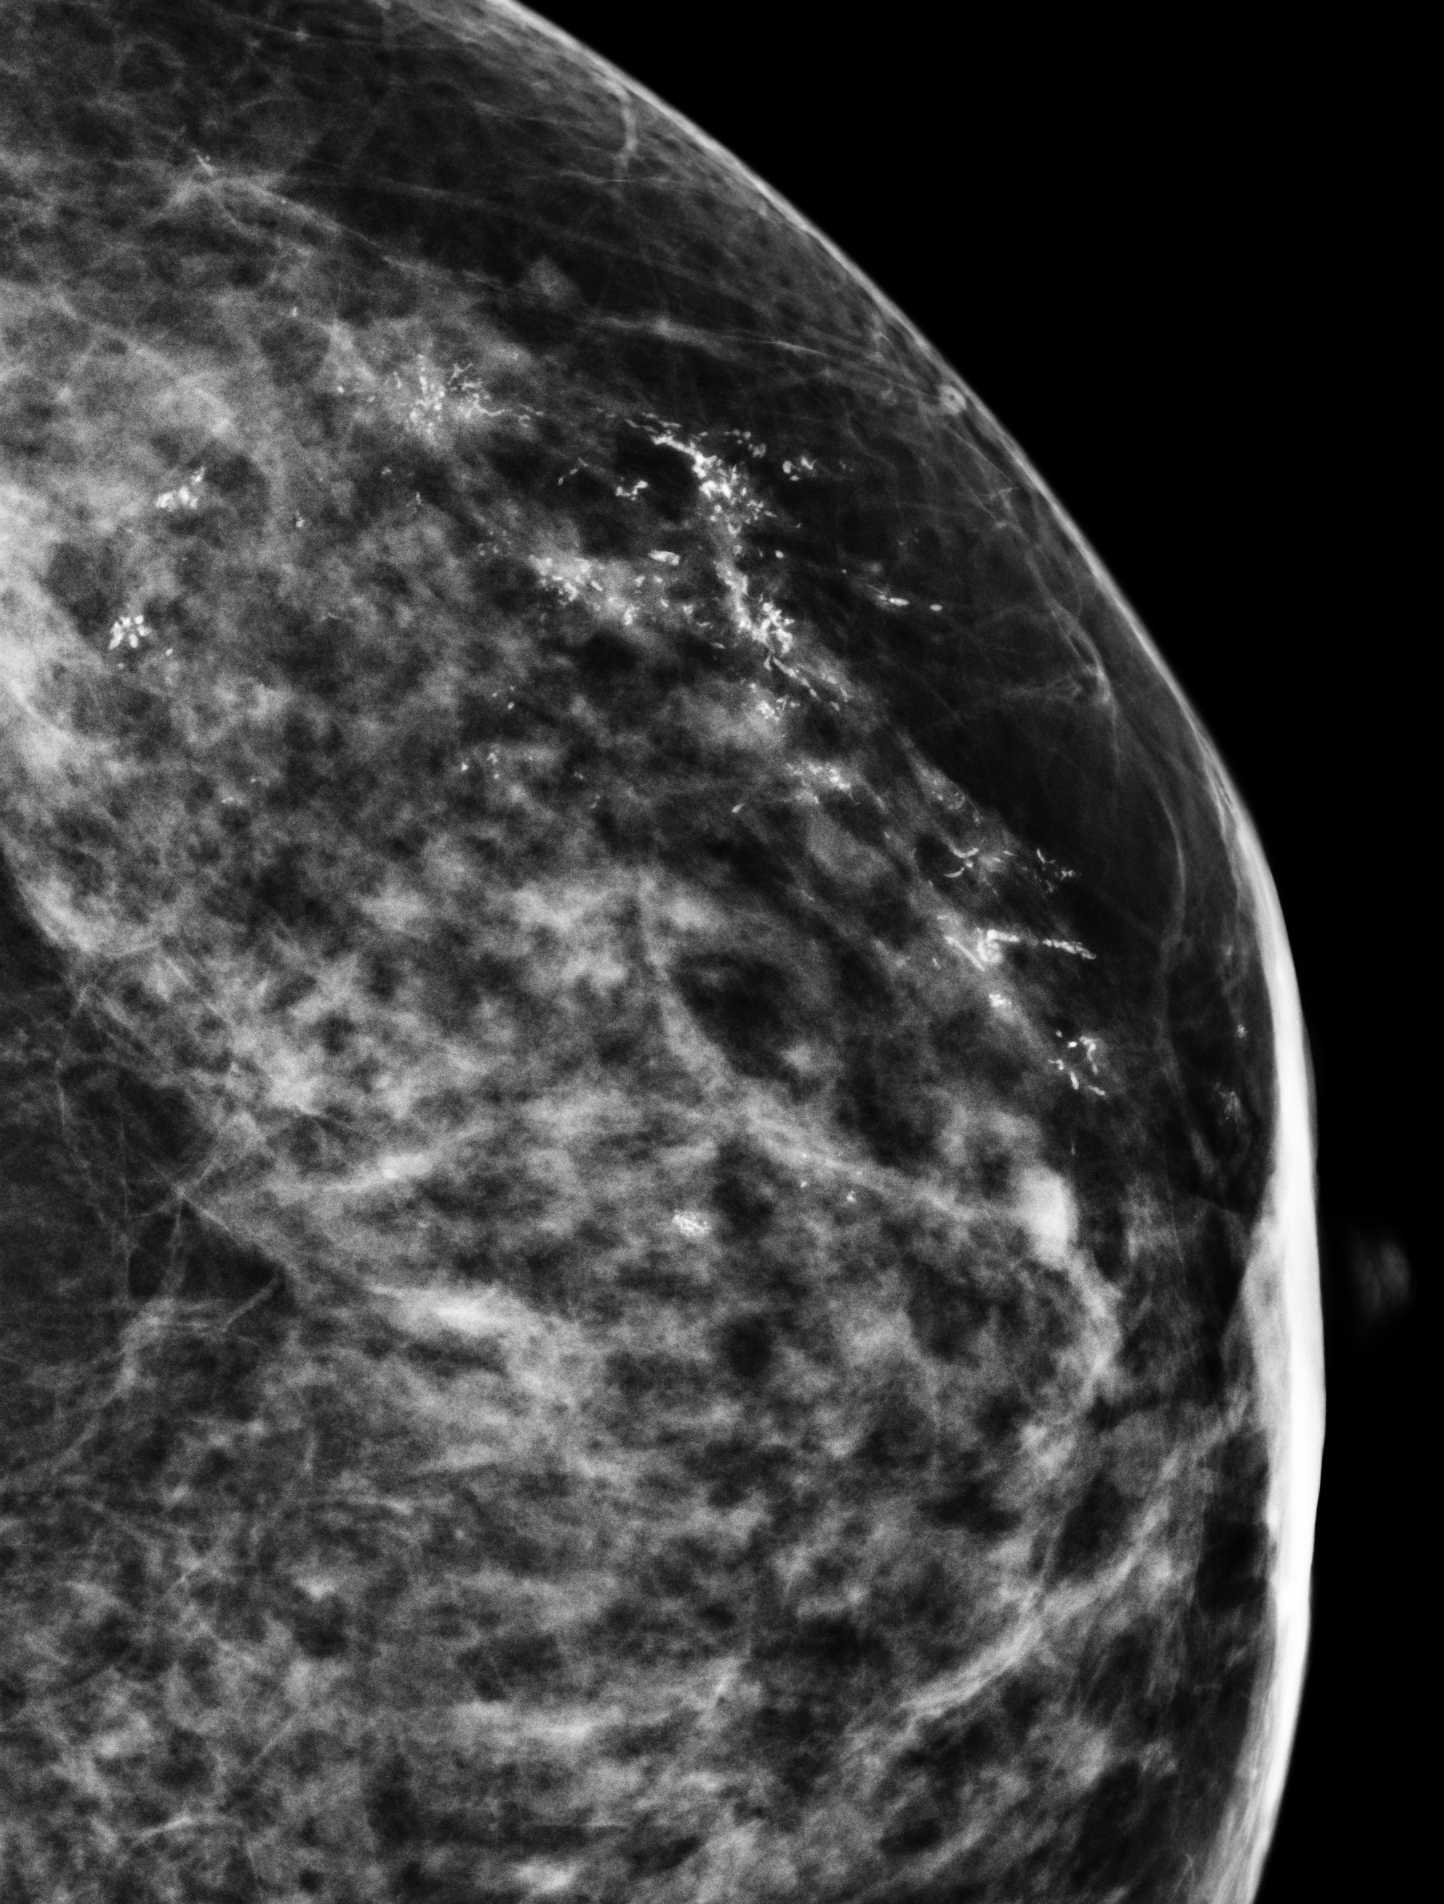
Part of a mammogram, cropped from the full view.
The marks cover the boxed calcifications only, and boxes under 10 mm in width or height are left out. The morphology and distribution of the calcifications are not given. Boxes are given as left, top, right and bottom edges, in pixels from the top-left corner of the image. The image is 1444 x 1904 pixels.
In the image, one box marks microcalcifications, at (left=42, top=136, right=1155, bottom=1216).